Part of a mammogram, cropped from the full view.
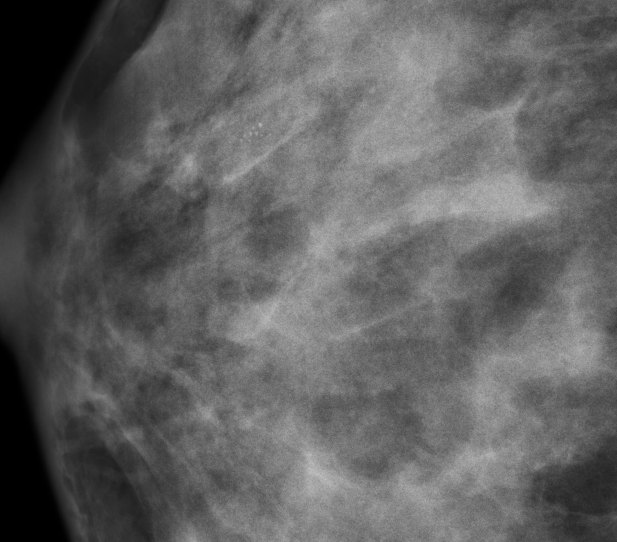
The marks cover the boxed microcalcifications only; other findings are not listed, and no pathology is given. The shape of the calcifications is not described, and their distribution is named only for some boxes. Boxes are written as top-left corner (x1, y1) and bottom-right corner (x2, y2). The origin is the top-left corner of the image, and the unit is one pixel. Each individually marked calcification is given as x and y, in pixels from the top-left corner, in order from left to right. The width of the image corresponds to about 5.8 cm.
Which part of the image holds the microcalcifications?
Marked: microcalcifications, at (x1=198, y1=89, x2=299, y2=162).
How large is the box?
The box measures about 10 x 7 mm (width x height).
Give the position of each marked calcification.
8 individual microcalcifications are marked: (x=241, y=140), (x=245, y=135), (x=249, y=140), (x=250, y=133), (x=253, y=127), (x=256, y=133), (x=260, y=124), (x=261, y=135).